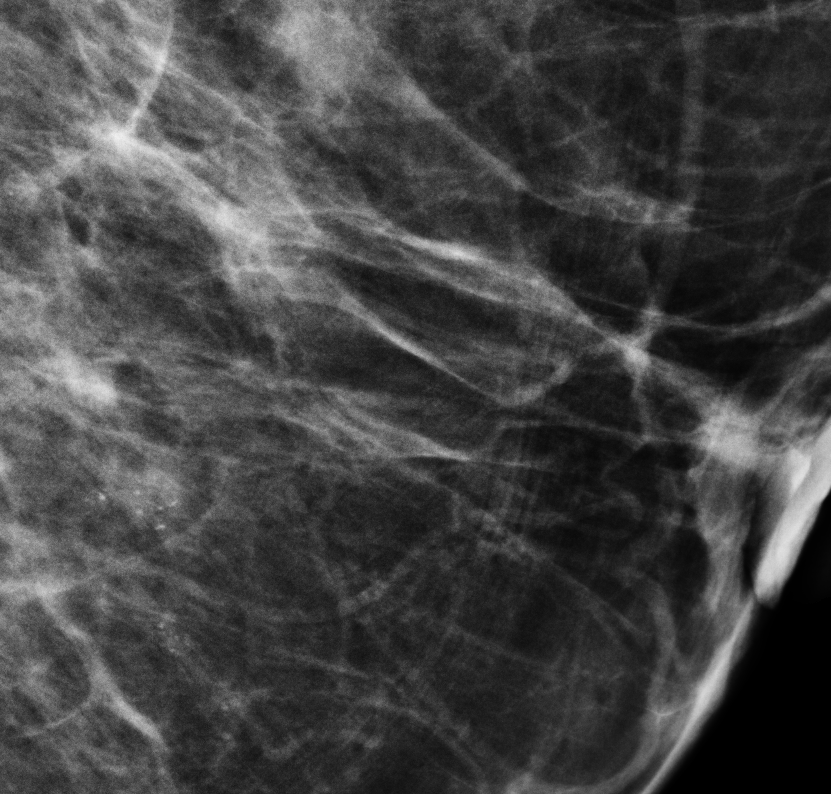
This image is cropped from a mammogram.
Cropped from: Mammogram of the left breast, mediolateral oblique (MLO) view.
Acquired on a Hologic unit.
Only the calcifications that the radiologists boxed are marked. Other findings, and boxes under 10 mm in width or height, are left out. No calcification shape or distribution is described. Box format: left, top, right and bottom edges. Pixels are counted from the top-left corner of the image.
Marked microcalcifications: {"left": 49, "top": 464, "right": 290, "bottom": 761}